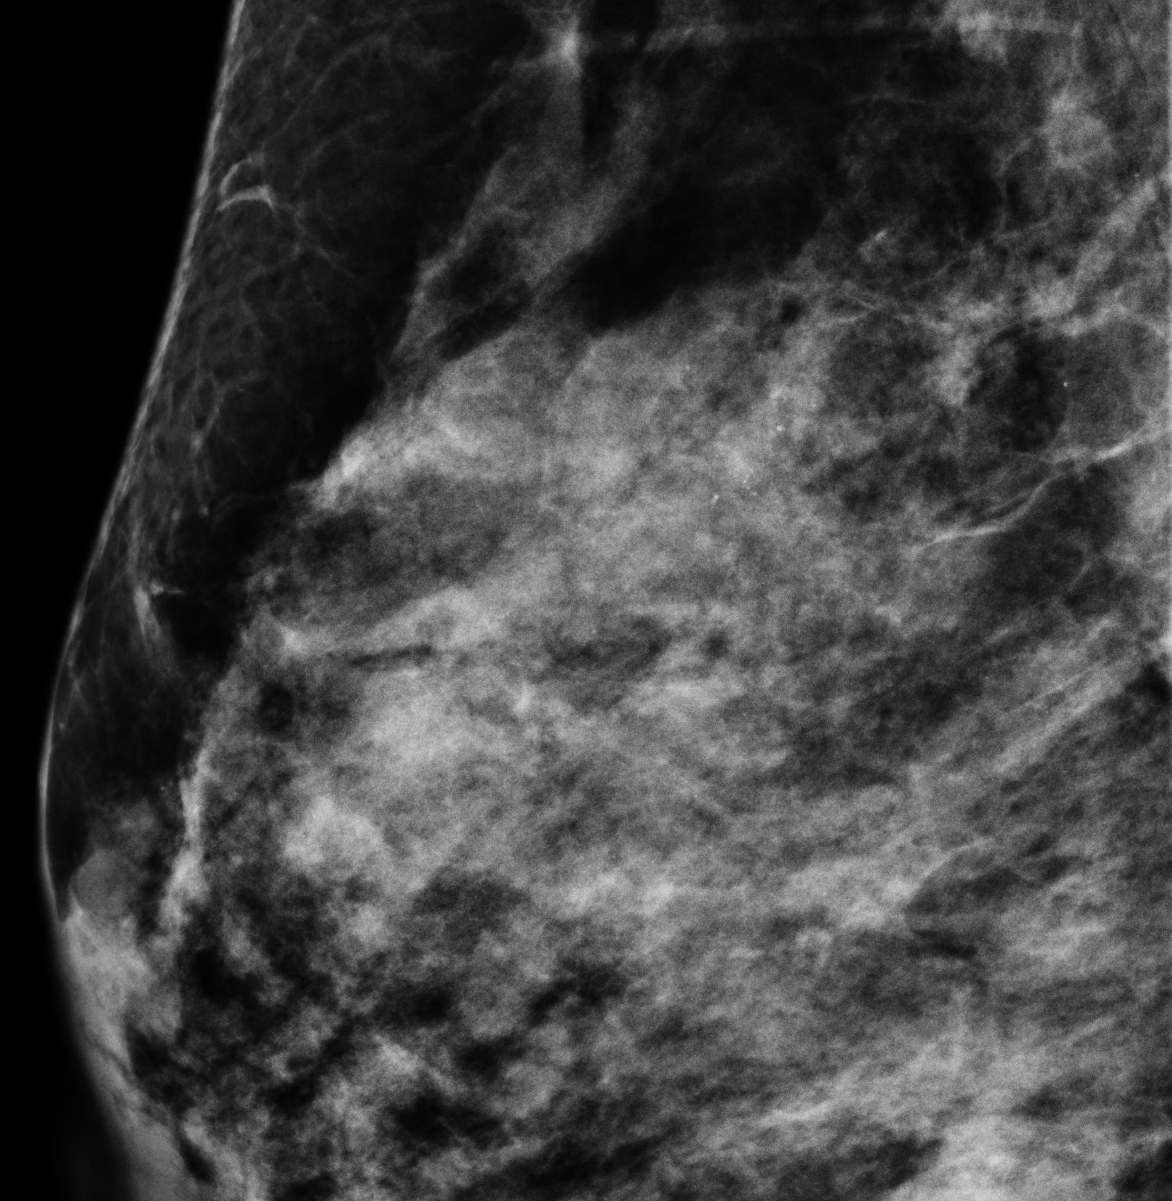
Cropped detail of a digital mammogram.
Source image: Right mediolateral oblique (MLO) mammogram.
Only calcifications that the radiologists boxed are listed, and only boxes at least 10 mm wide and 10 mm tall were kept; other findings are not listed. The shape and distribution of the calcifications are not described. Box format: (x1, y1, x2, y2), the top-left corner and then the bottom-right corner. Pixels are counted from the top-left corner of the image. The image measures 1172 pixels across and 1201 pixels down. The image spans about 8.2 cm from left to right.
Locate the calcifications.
Microcalcifications are marked (one box): (613, 341, 911, 576).
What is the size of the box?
Size of the box: about 21 x 16 mm (width x height).